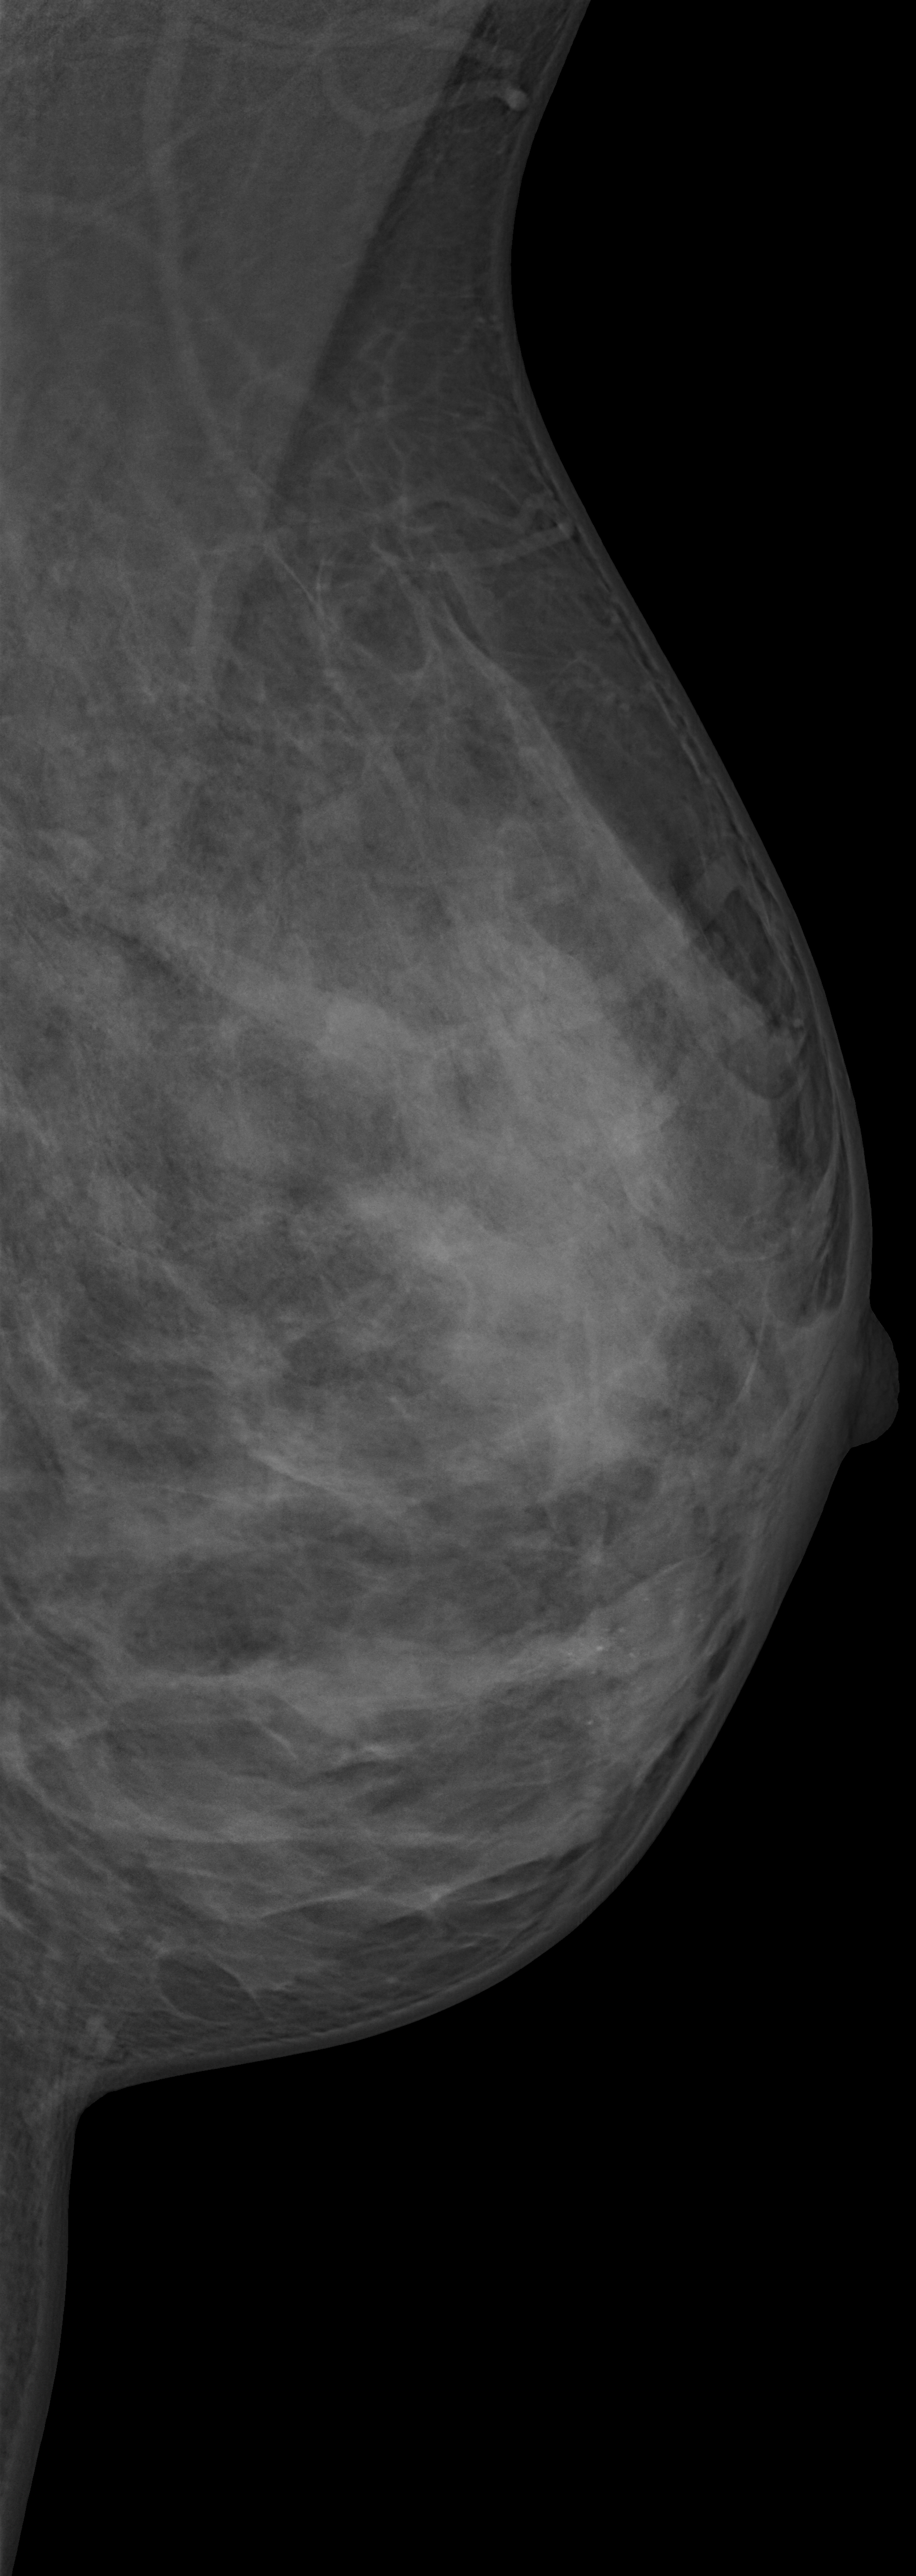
Examination: mammography. Left breast, mediolateral oblique (MLO) view.
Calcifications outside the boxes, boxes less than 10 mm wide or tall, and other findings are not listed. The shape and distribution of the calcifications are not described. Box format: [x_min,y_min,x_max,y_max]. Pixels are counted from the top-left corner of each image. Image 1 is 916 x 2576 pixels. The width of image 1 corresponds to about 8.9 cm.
Marked in image 1: microcalcifications, at [547,1573,711,1745].
Size of the box: about 16 x 17 mm (width x height).
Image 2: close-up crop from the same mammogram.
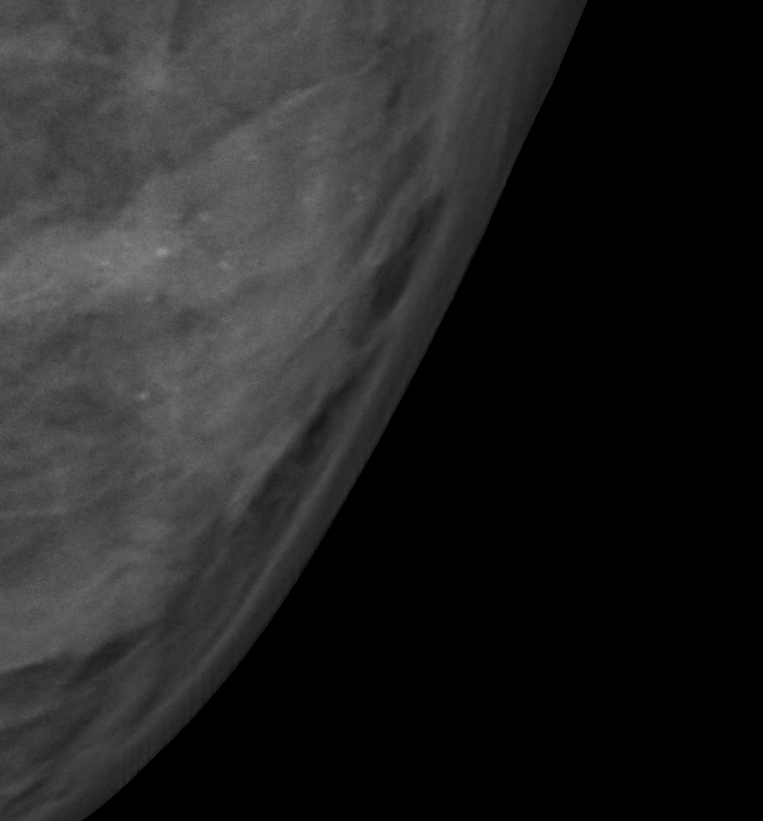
In image 2, one box marks microcalcifications, at [60,107,377,440].